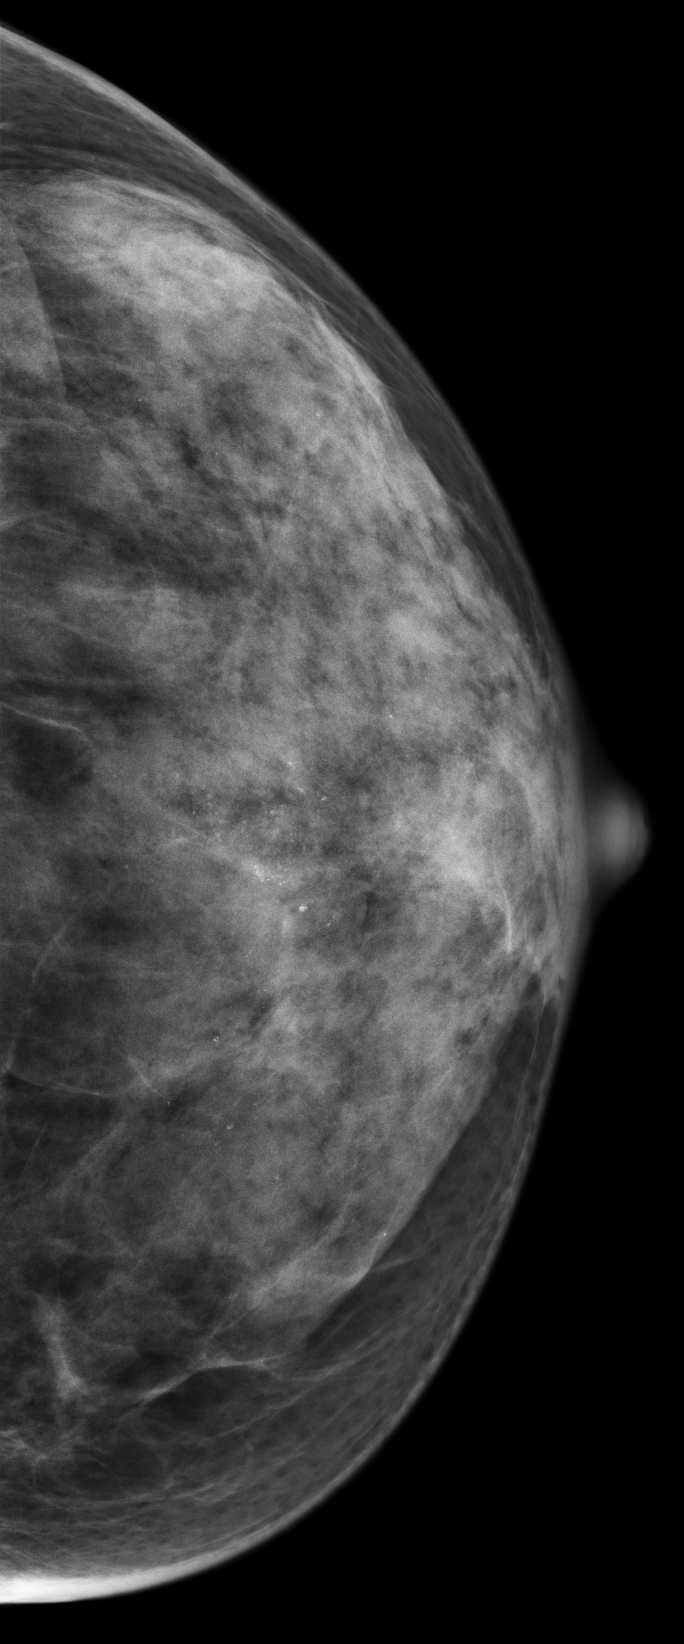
This image is cropped from a mammogram.
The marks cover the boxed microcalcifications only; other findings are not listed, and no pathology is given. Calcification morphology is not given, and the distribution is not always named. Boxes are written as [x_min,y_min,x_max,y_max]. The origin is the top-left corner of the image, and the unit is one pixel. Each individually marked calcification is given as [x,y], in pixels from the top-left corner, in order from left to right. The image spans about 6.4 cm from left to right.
The radiologists marked microcalcifications: [68,672,412,1210].
Size of the box: about 32 x 51 mm (width x height).
The radiologists marked 26 calcifications individually, at [126,866], [168,1102], [169,1111], [177,775], [193,812], [204,786], [209,795], [209,804], [215,1040], [216,1143], [228,1127], [234,1104], [244,822], [255,867], [255,1104], [257,872], [268,879], [272,812], [276,1177], [280,883], [290,763], [301,790], [301,908], [323,798], [328,924], [390,716].